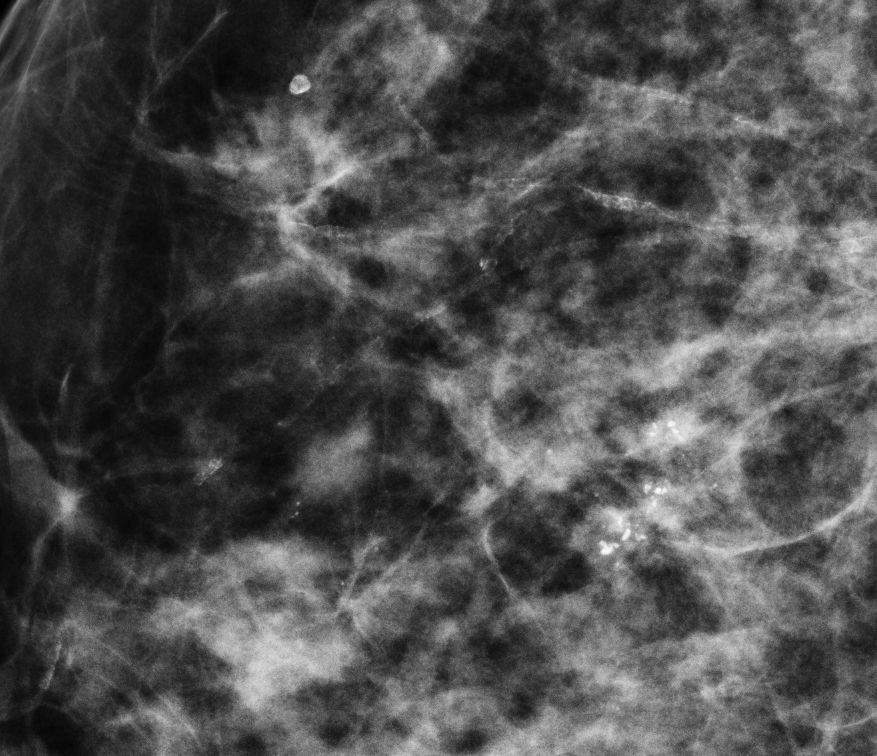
Close-up crop from a mammogram.
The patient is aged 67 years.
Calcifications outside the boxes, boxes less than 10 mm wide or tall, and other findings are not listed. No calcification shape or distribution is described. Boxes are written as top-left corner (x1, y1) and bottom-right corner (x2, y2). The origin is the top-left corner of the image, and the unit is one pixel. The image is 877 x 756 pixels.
Marked: calcifications, at (x1=494, y1=344, x2=753, y2=594).